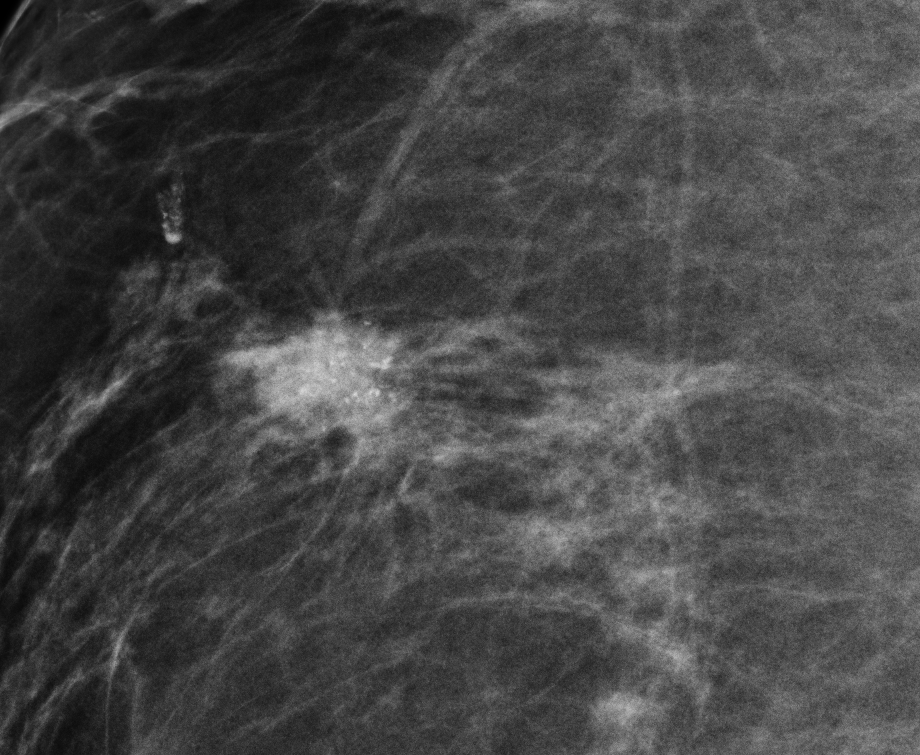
Cropped detail of a digital mammogram.
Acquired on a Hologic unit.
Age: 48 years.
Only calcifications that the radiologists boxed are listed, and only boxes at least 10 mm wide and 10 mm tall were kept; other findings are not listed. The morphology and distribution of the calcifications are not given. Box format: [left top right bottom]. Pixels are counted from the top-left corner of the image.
The radiologists marked calcifications: [224 298 422 454].